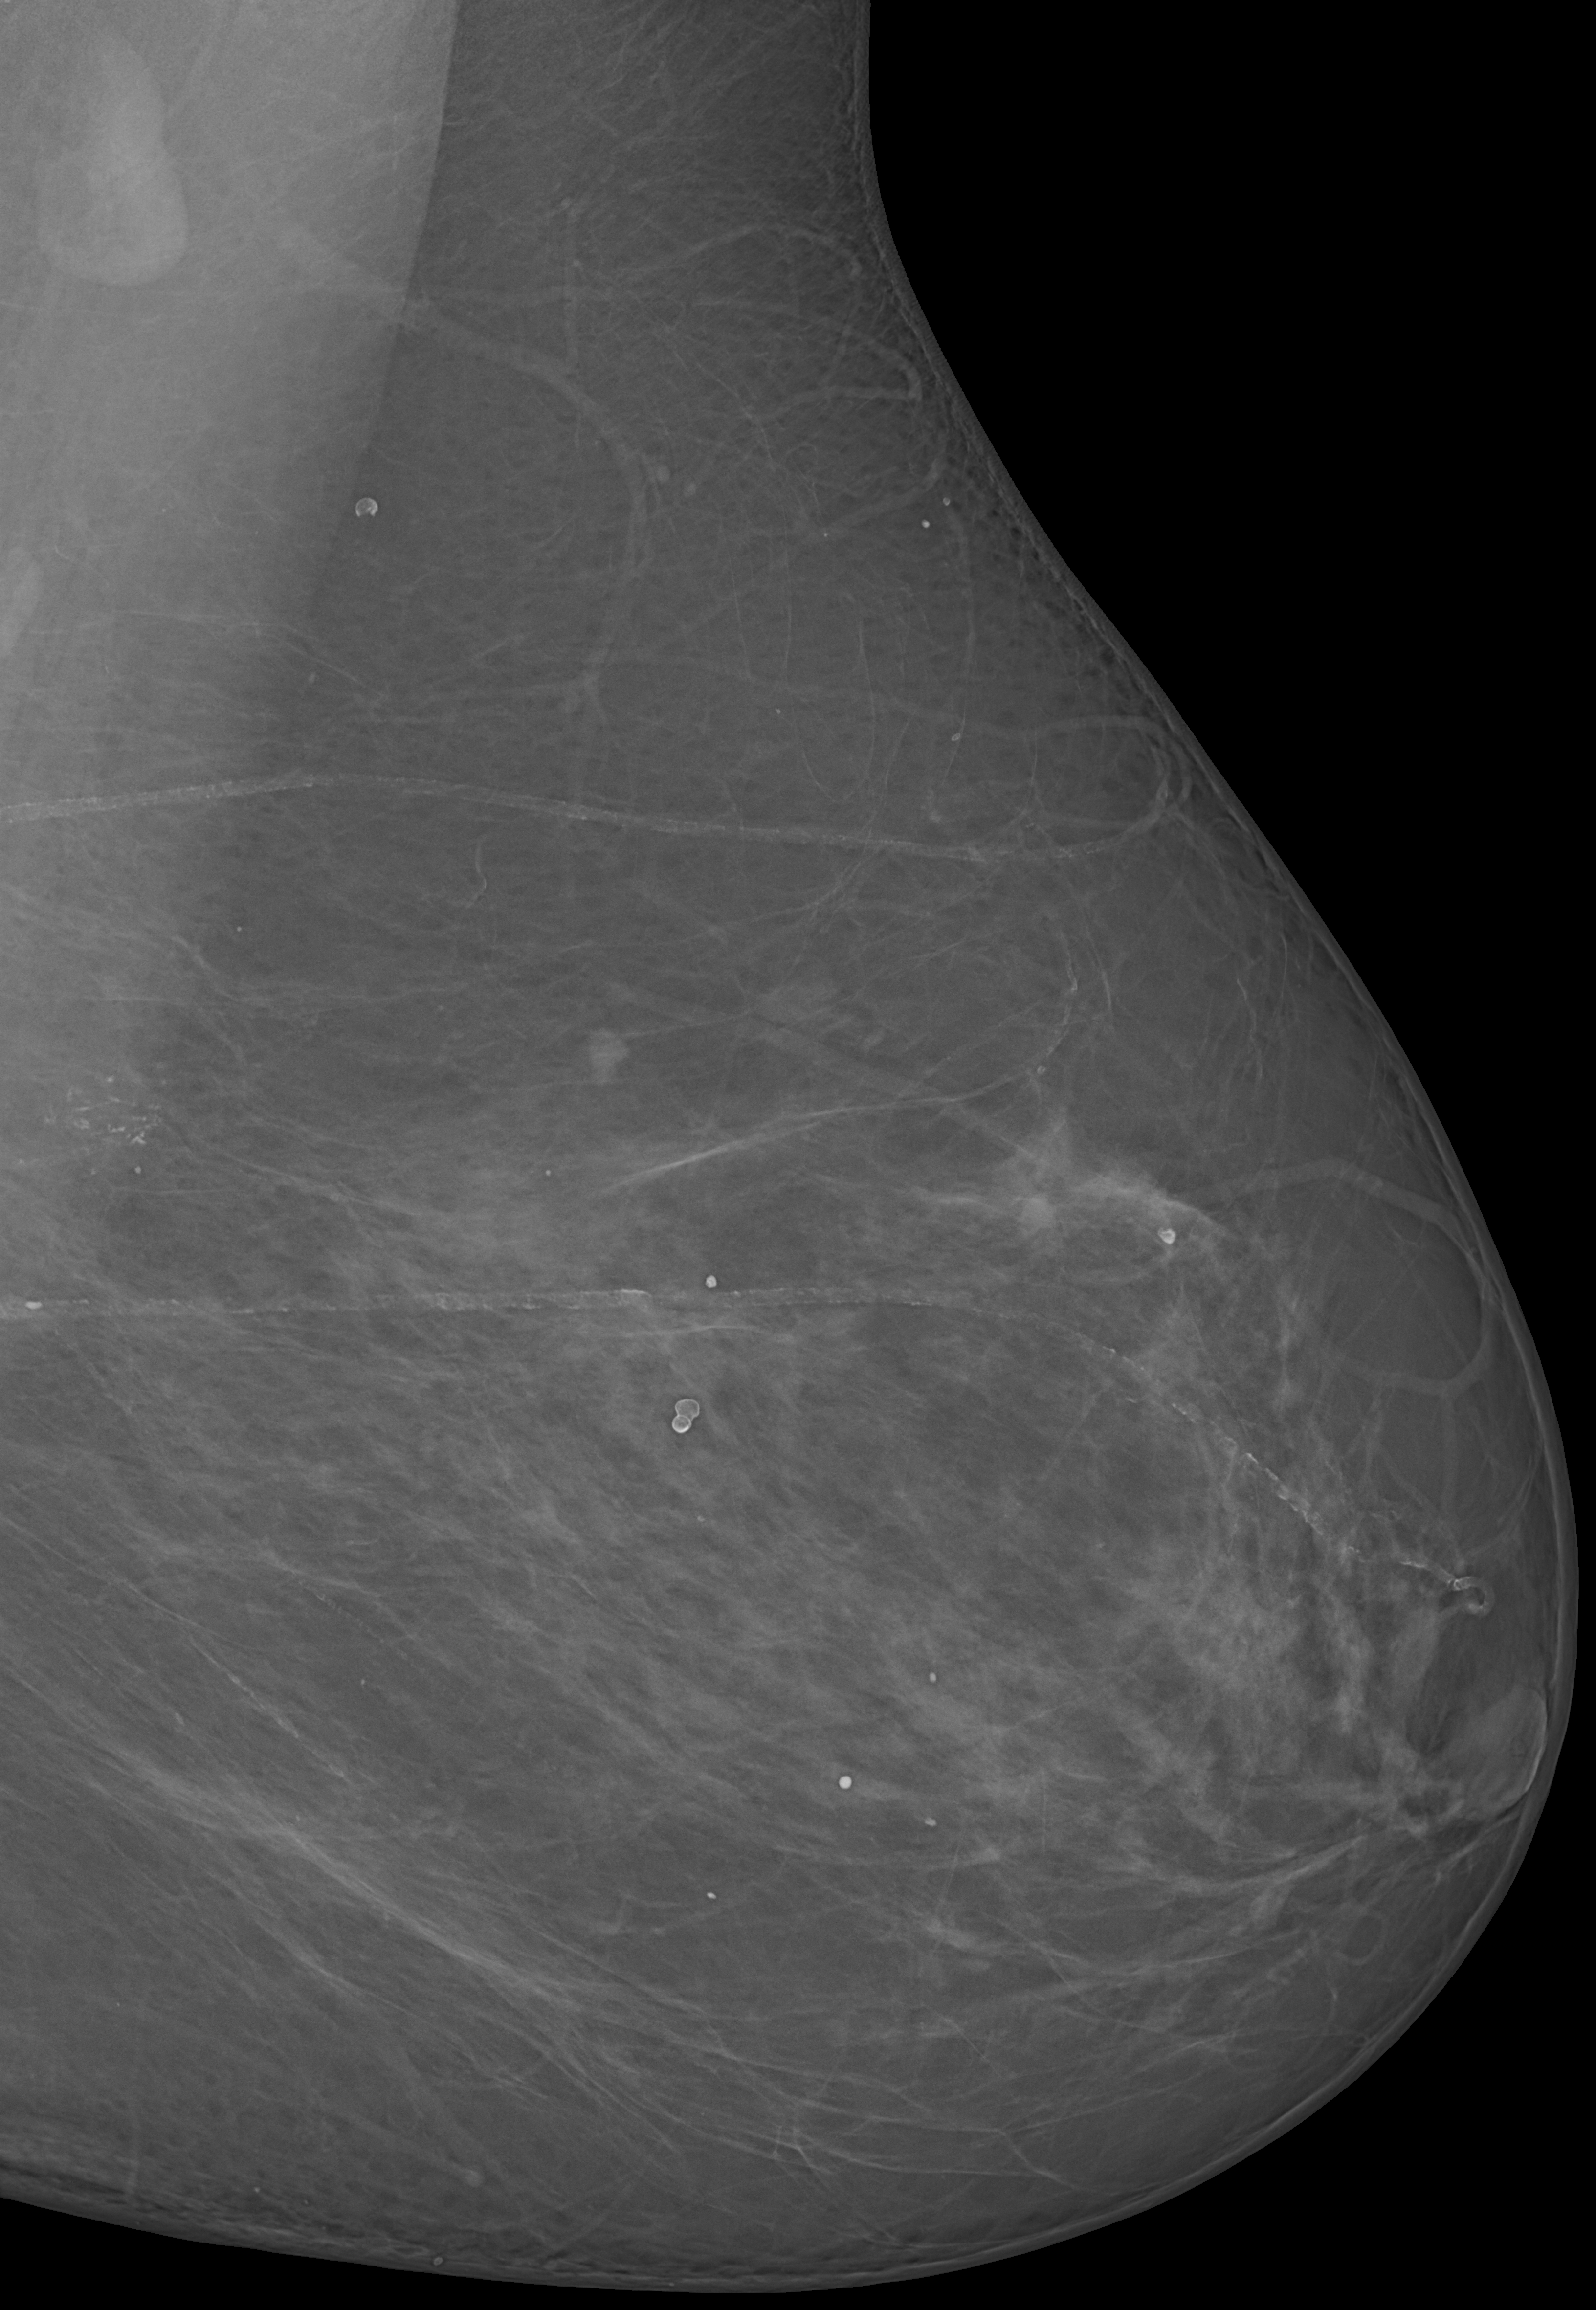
Examination: mammography. Left breast, MLO view.
Acquired on a Philips unit.
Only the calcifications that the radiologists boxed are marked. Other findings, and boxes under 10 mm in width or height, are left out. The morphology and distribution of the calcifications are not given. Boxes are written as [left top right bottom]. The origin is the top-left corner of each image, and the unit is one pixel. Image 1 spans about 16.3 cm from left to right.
Marked calcifications in image 1: [29 1064 175 1177]
Box size (width x height): about 15 x 12 mm
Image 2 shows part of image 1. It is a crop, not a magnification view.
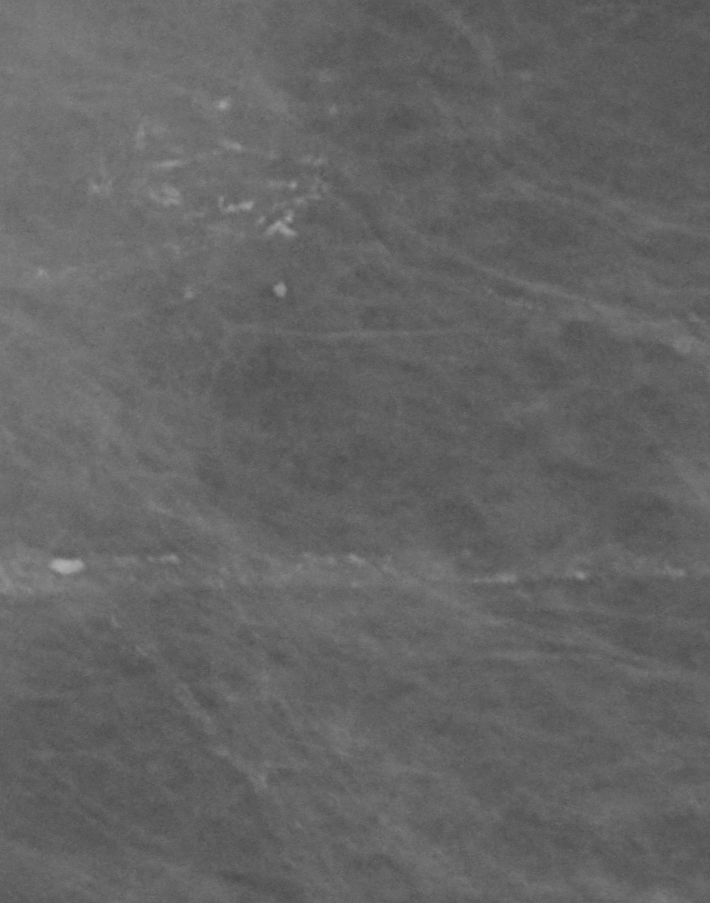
Marked calcifications in image 2: [58 72 356 304]